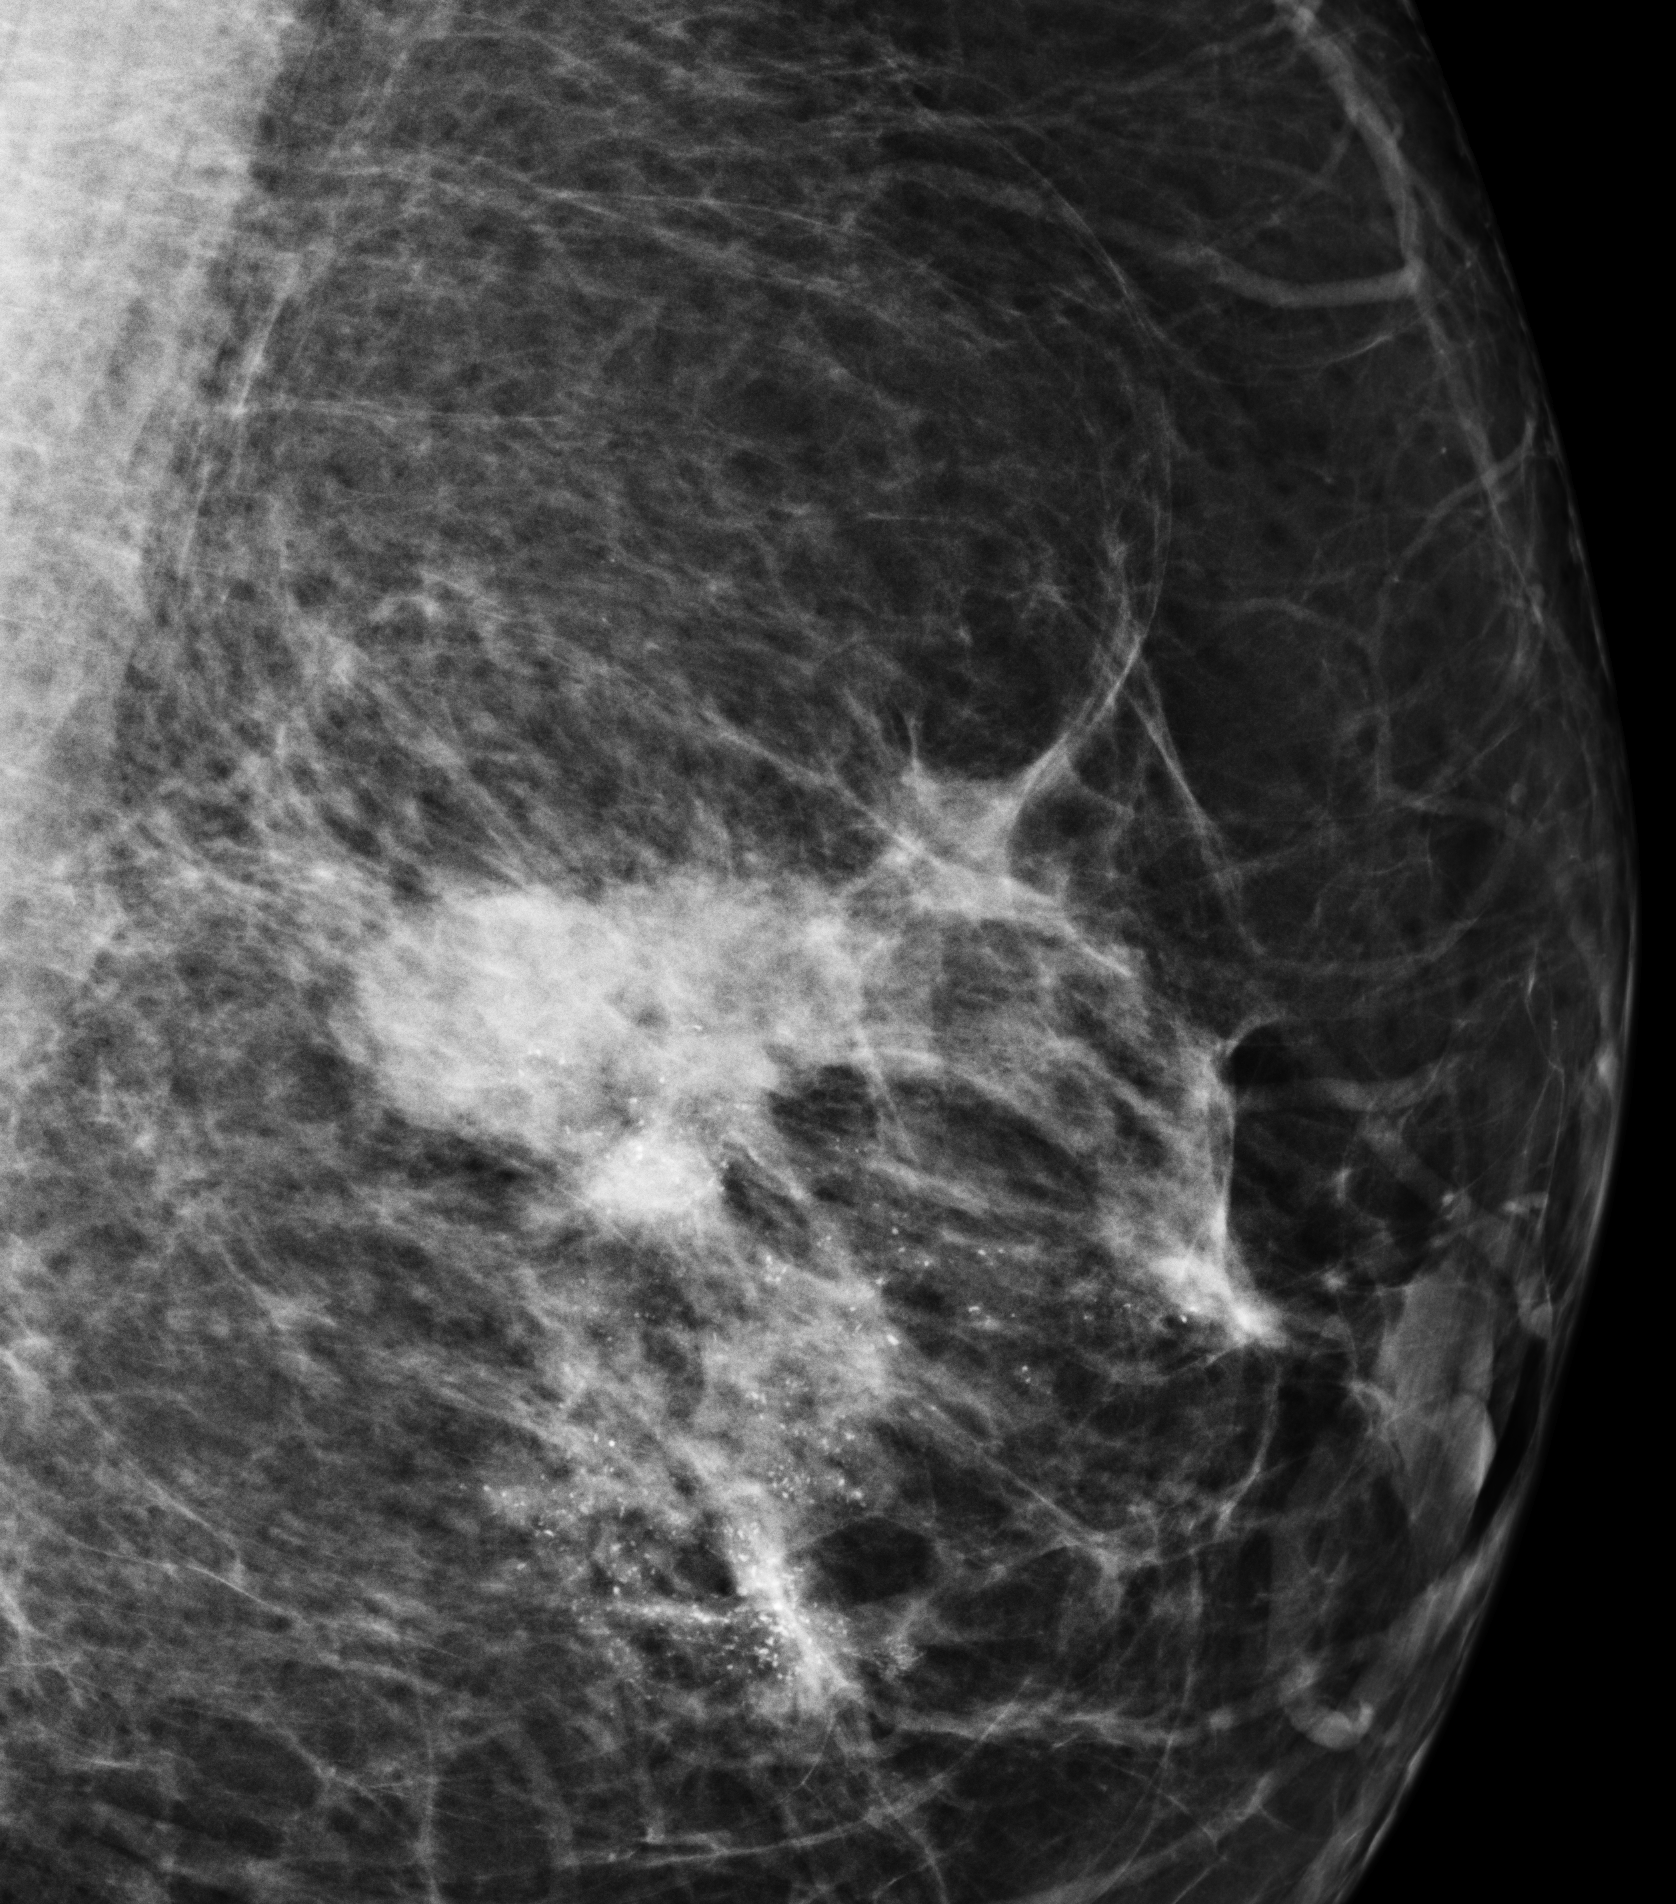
Close-up crop from a mammogram.
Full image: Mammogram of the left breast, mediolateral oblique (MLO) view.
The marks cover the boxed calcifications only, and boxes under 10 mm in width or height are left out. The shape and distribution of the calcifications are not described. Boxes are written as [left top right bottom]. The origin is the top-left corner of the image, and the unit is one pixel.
Marked: calcifications, at [354 826 1363 1717].